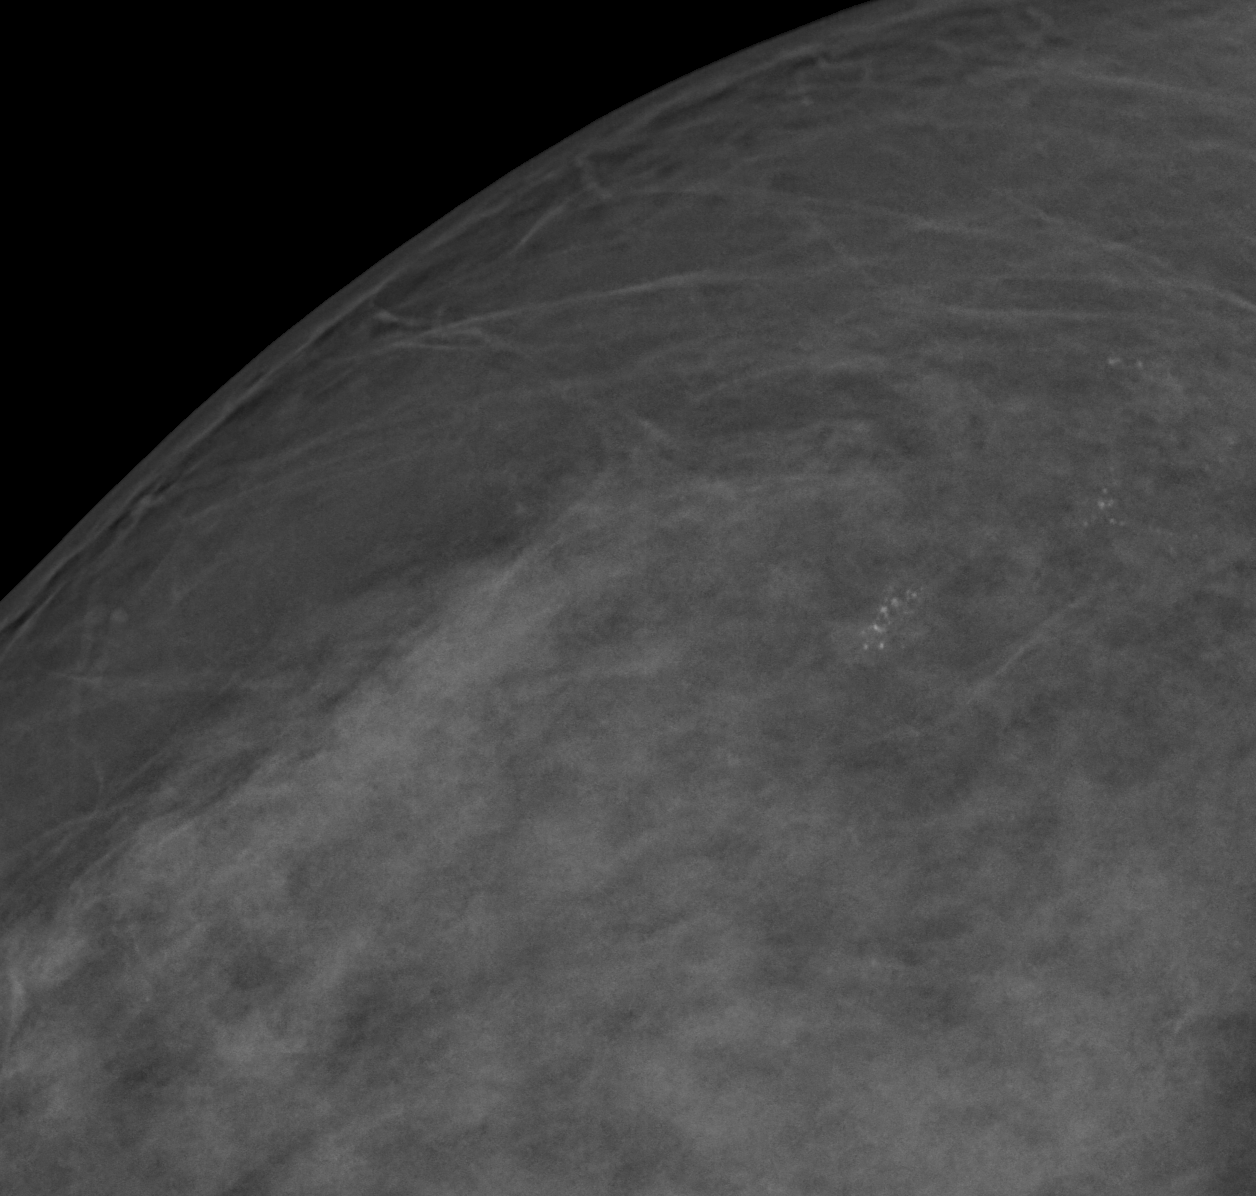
This image is cropped from a mammogram.
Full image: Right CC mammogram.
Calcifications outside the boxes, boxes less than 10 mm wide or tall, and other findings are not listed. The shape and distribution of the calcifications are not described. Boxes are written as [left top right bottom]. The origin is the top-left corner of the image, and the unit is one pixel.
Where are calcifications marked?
Marked: microcalcifications, at [838 326 1242 689].